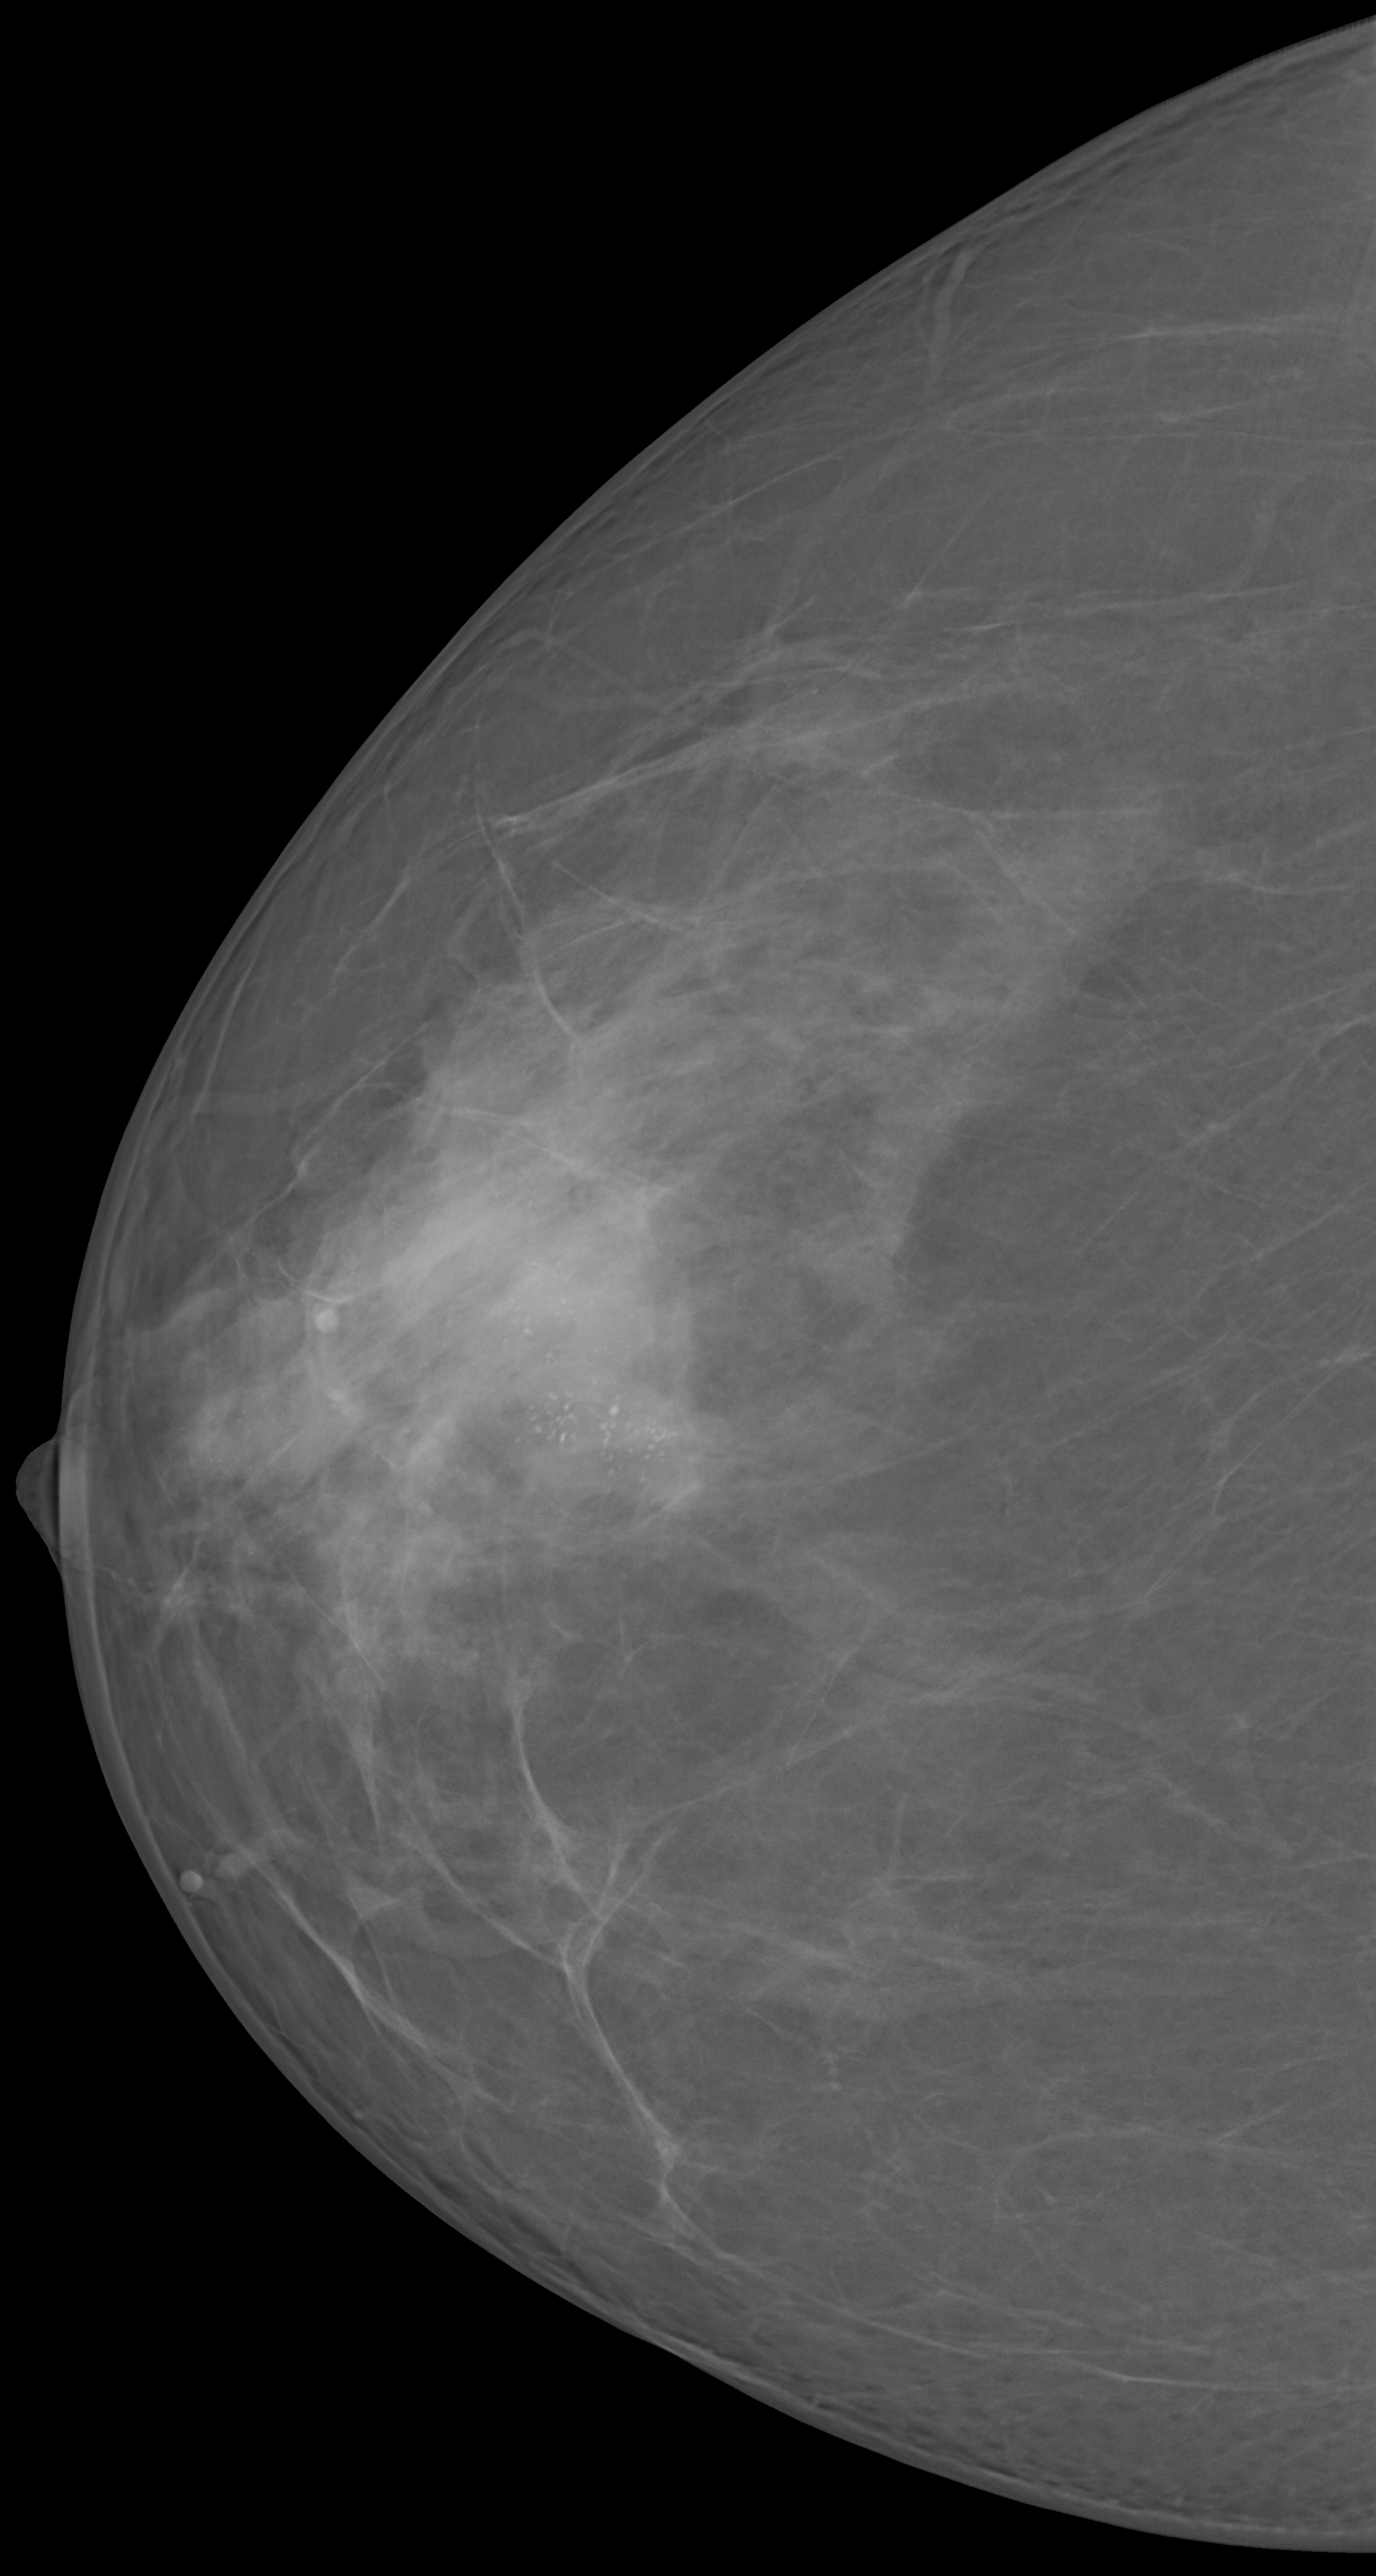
Digital mammography, right breast, CC projection.
The image comes from a Philips system.
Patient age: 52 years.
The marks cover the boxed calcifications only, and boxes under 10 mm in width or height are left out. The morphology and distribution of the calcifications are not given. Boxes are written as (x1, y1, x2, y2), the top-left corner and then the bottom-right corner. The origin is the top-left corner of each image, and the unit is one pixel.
Marked in image 1: calcifications, at (180, 1140, 721, 1488).
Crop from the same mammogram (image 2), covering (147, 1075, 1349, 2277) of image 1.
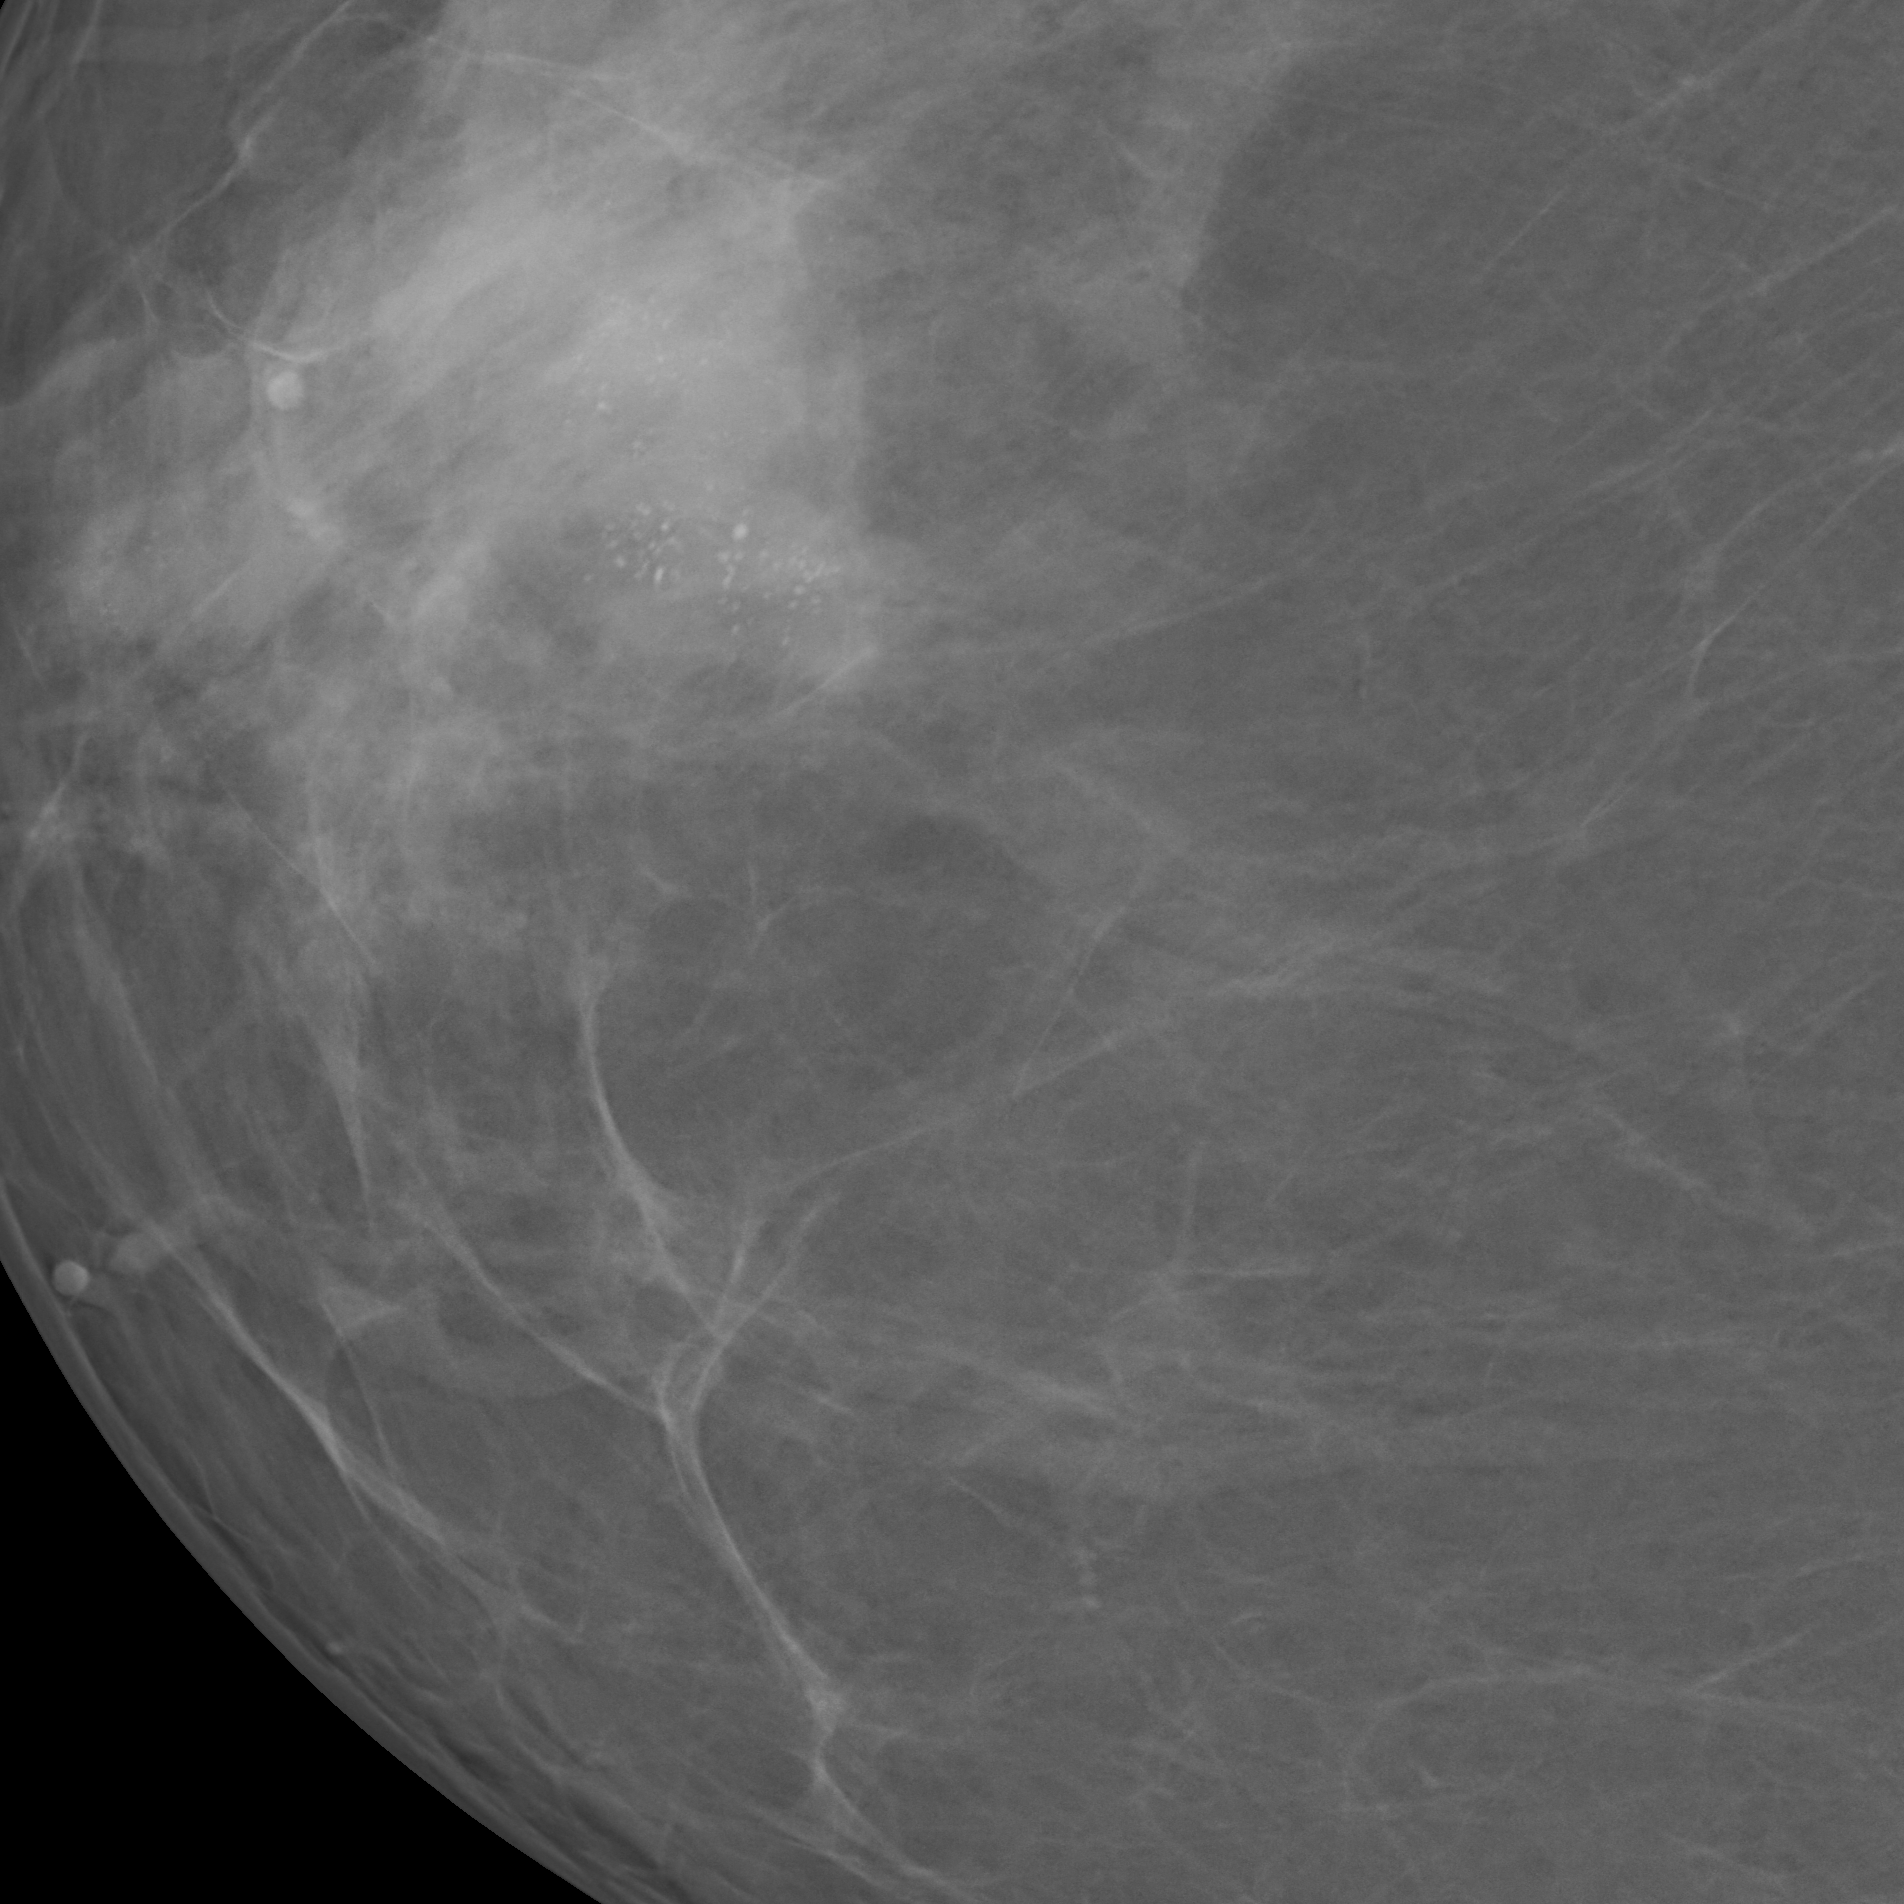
In image 2, the box around the marked calcifications lies at (53, 104, 910, 654).